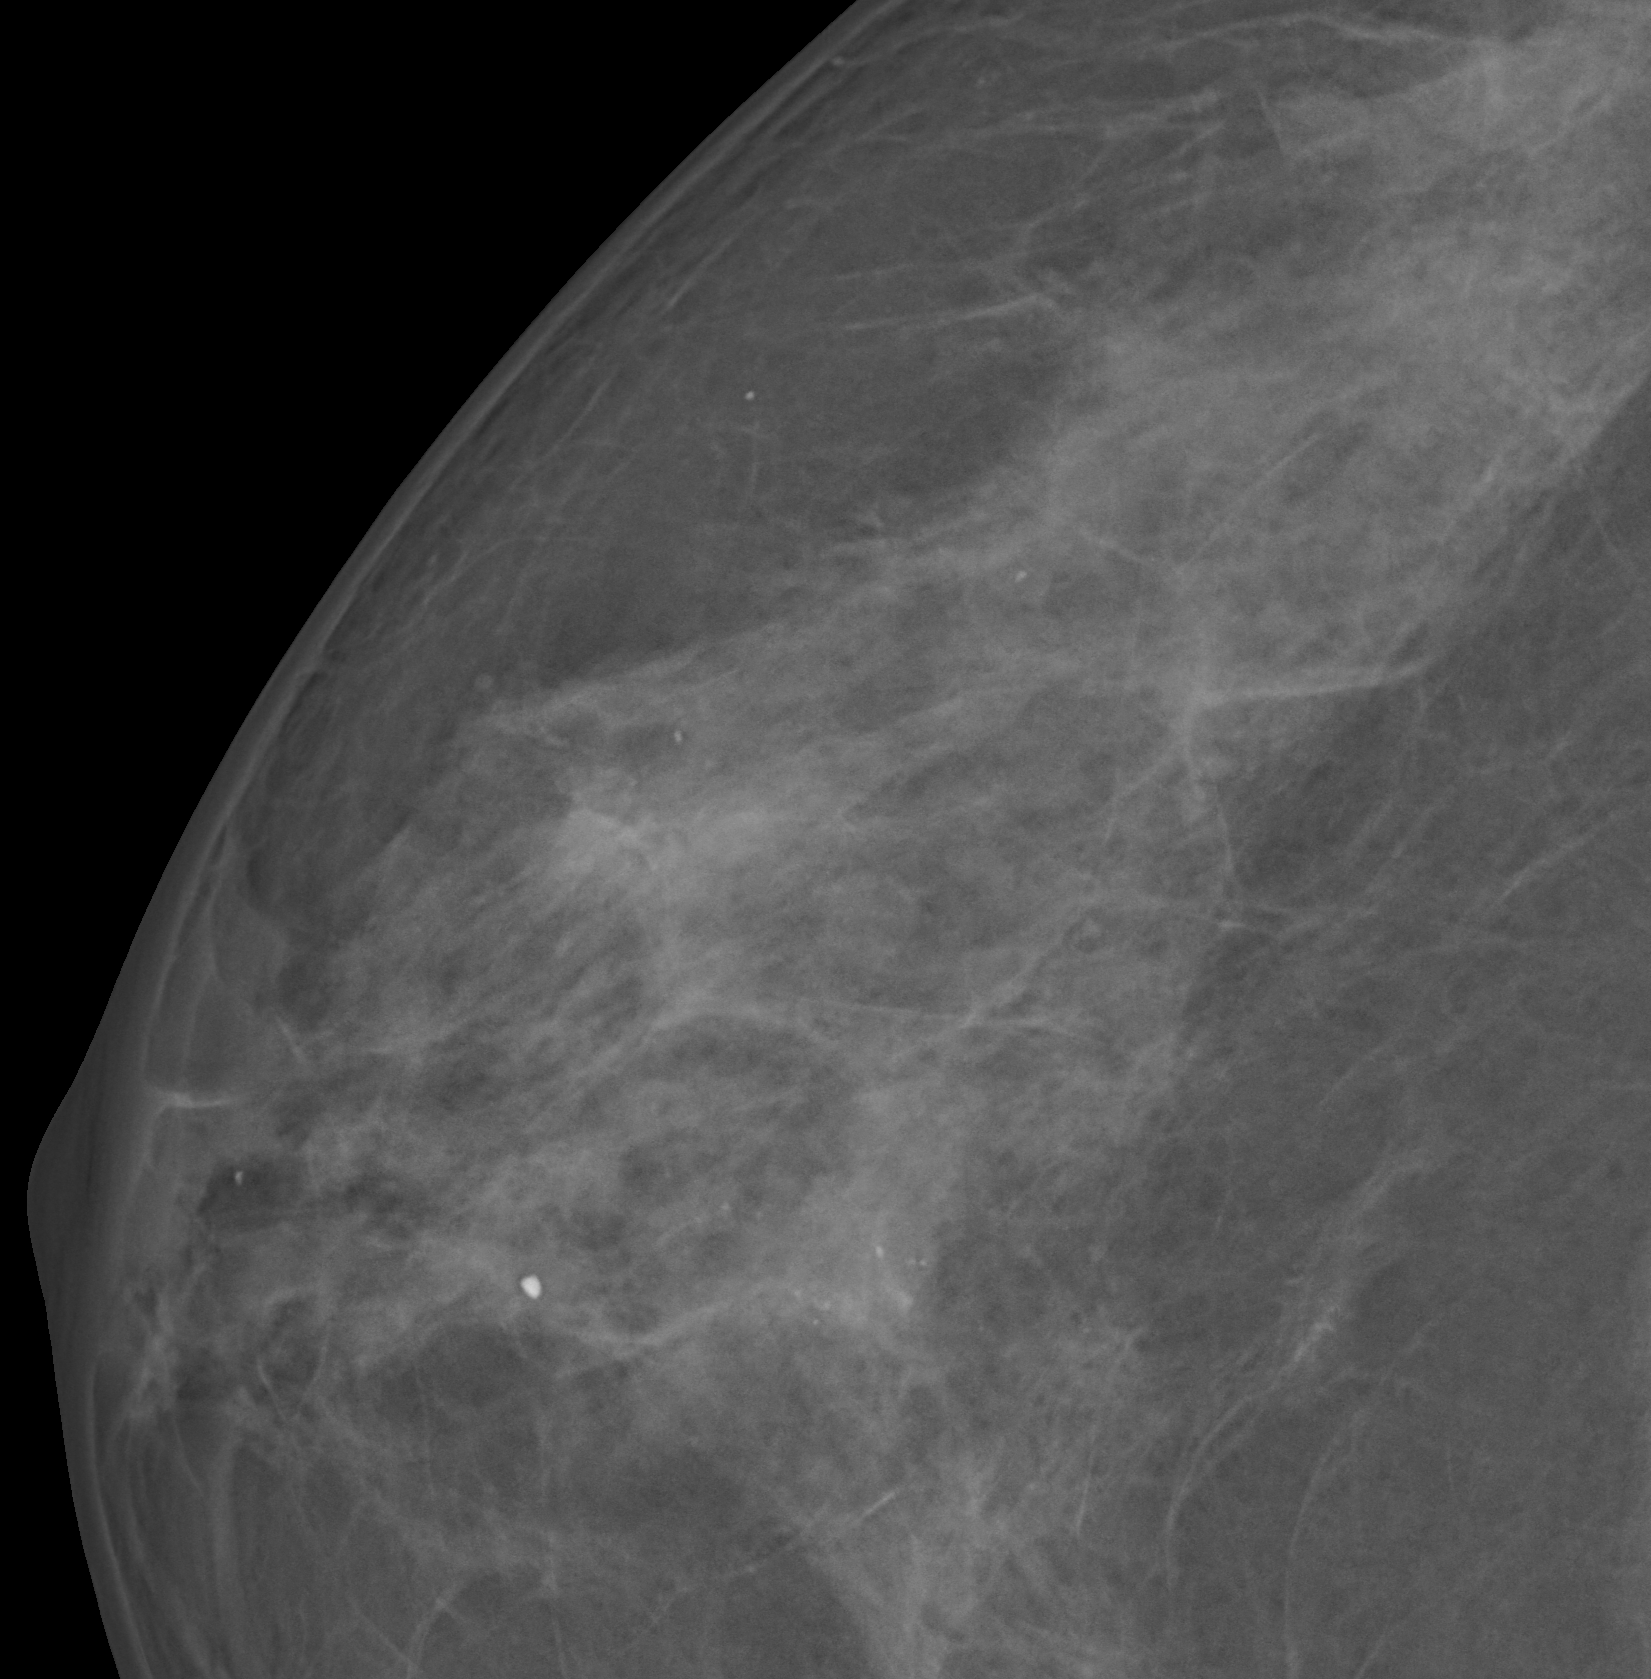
Part of a mammogram, cropped from the full view.
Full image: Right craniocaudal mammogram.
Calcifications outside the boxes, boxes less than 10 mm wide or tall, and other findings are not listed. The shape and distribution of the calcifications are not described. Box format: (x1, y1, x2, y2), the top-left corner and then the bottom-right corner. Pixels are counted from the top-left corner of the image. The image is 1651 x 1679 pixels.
The radiologists marked calcifications: (665, 1151, 1353, 1367).